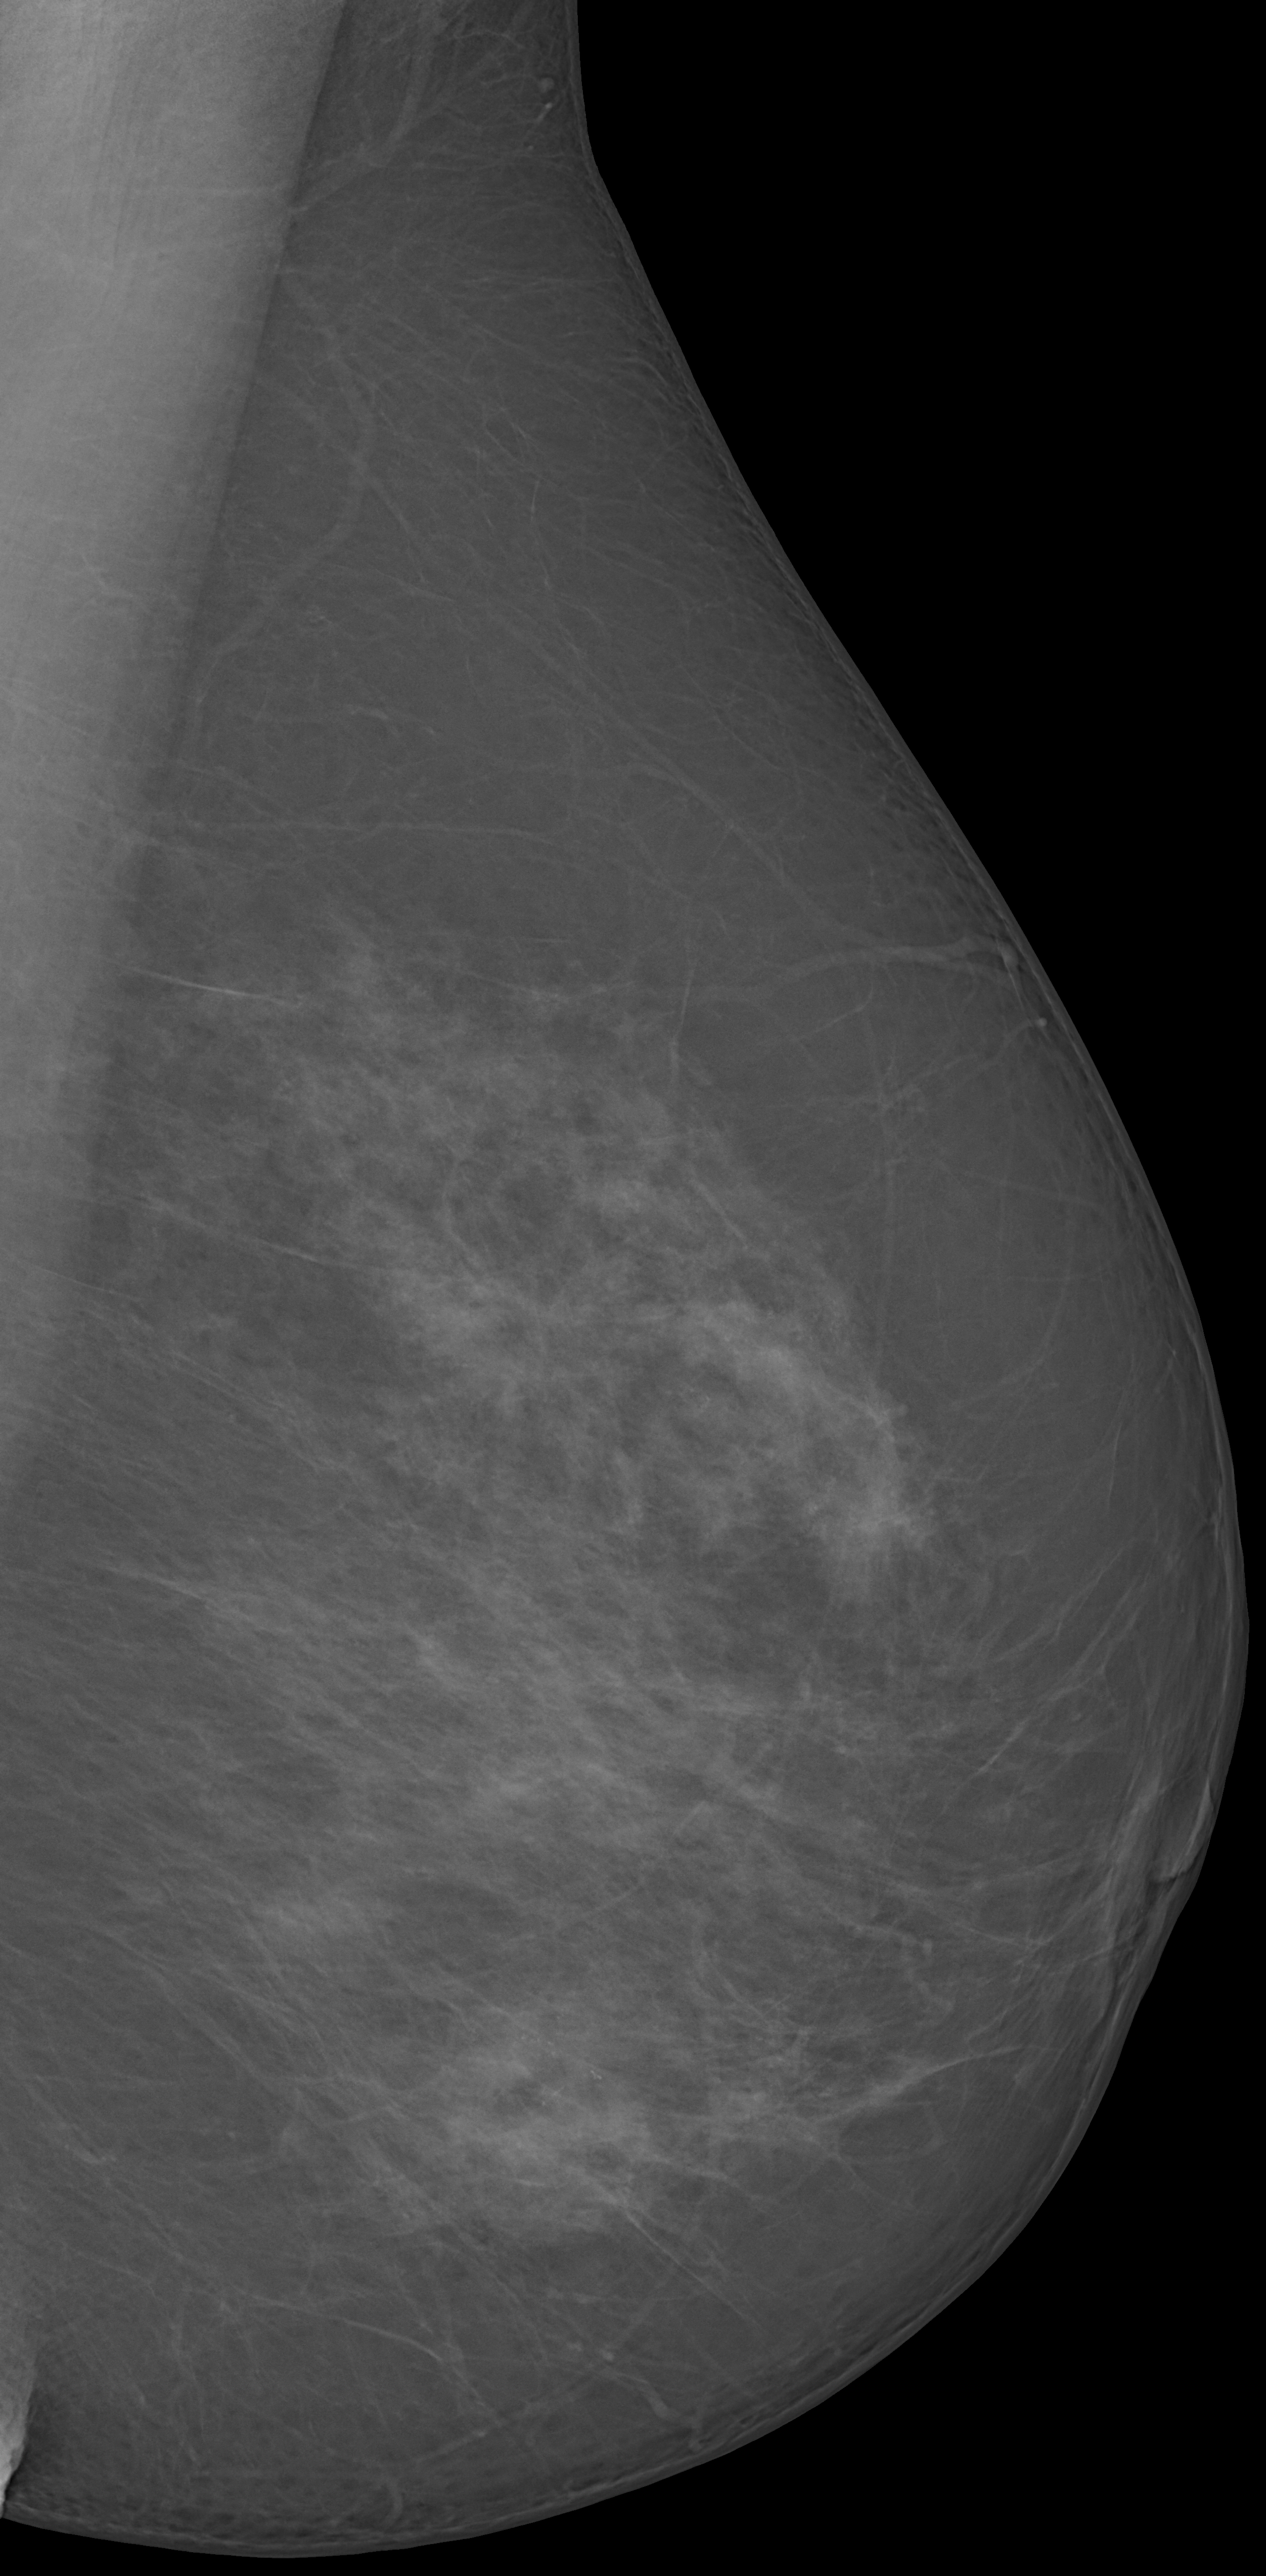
Mediolateral oblique view, left breast, digital mammogram.
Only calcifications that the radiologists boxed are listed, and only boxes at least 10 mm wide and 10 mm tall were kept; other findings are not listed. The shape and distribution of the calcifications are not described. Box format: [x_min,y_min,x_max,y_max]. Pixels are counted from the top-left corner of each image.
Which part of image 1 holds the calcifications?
Microcalcifications are marked in image 1 (one box): [444,1991,648,2174].
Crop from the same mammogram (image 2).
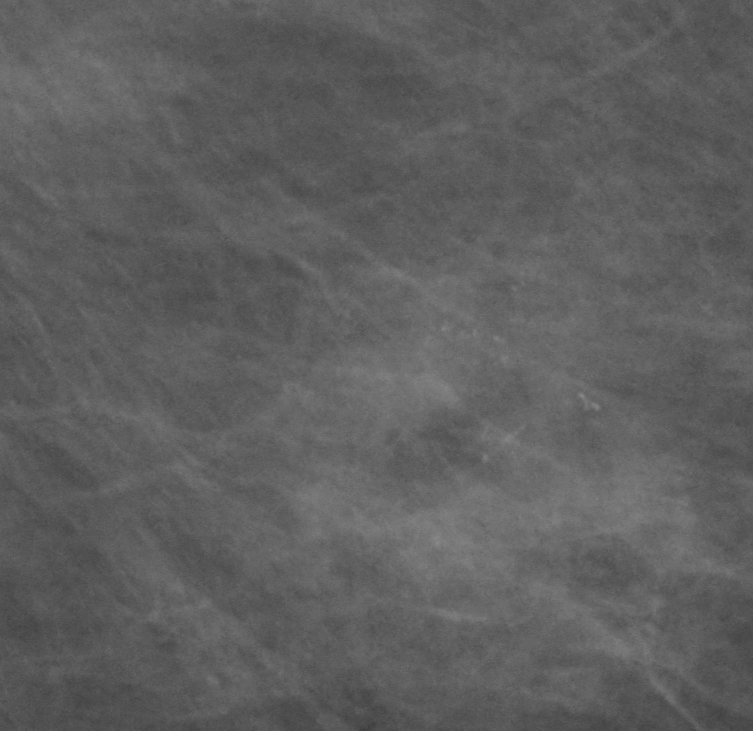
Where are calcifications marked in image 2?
In image 2, the box around the marked calcifications lies at [288,236,692,598].